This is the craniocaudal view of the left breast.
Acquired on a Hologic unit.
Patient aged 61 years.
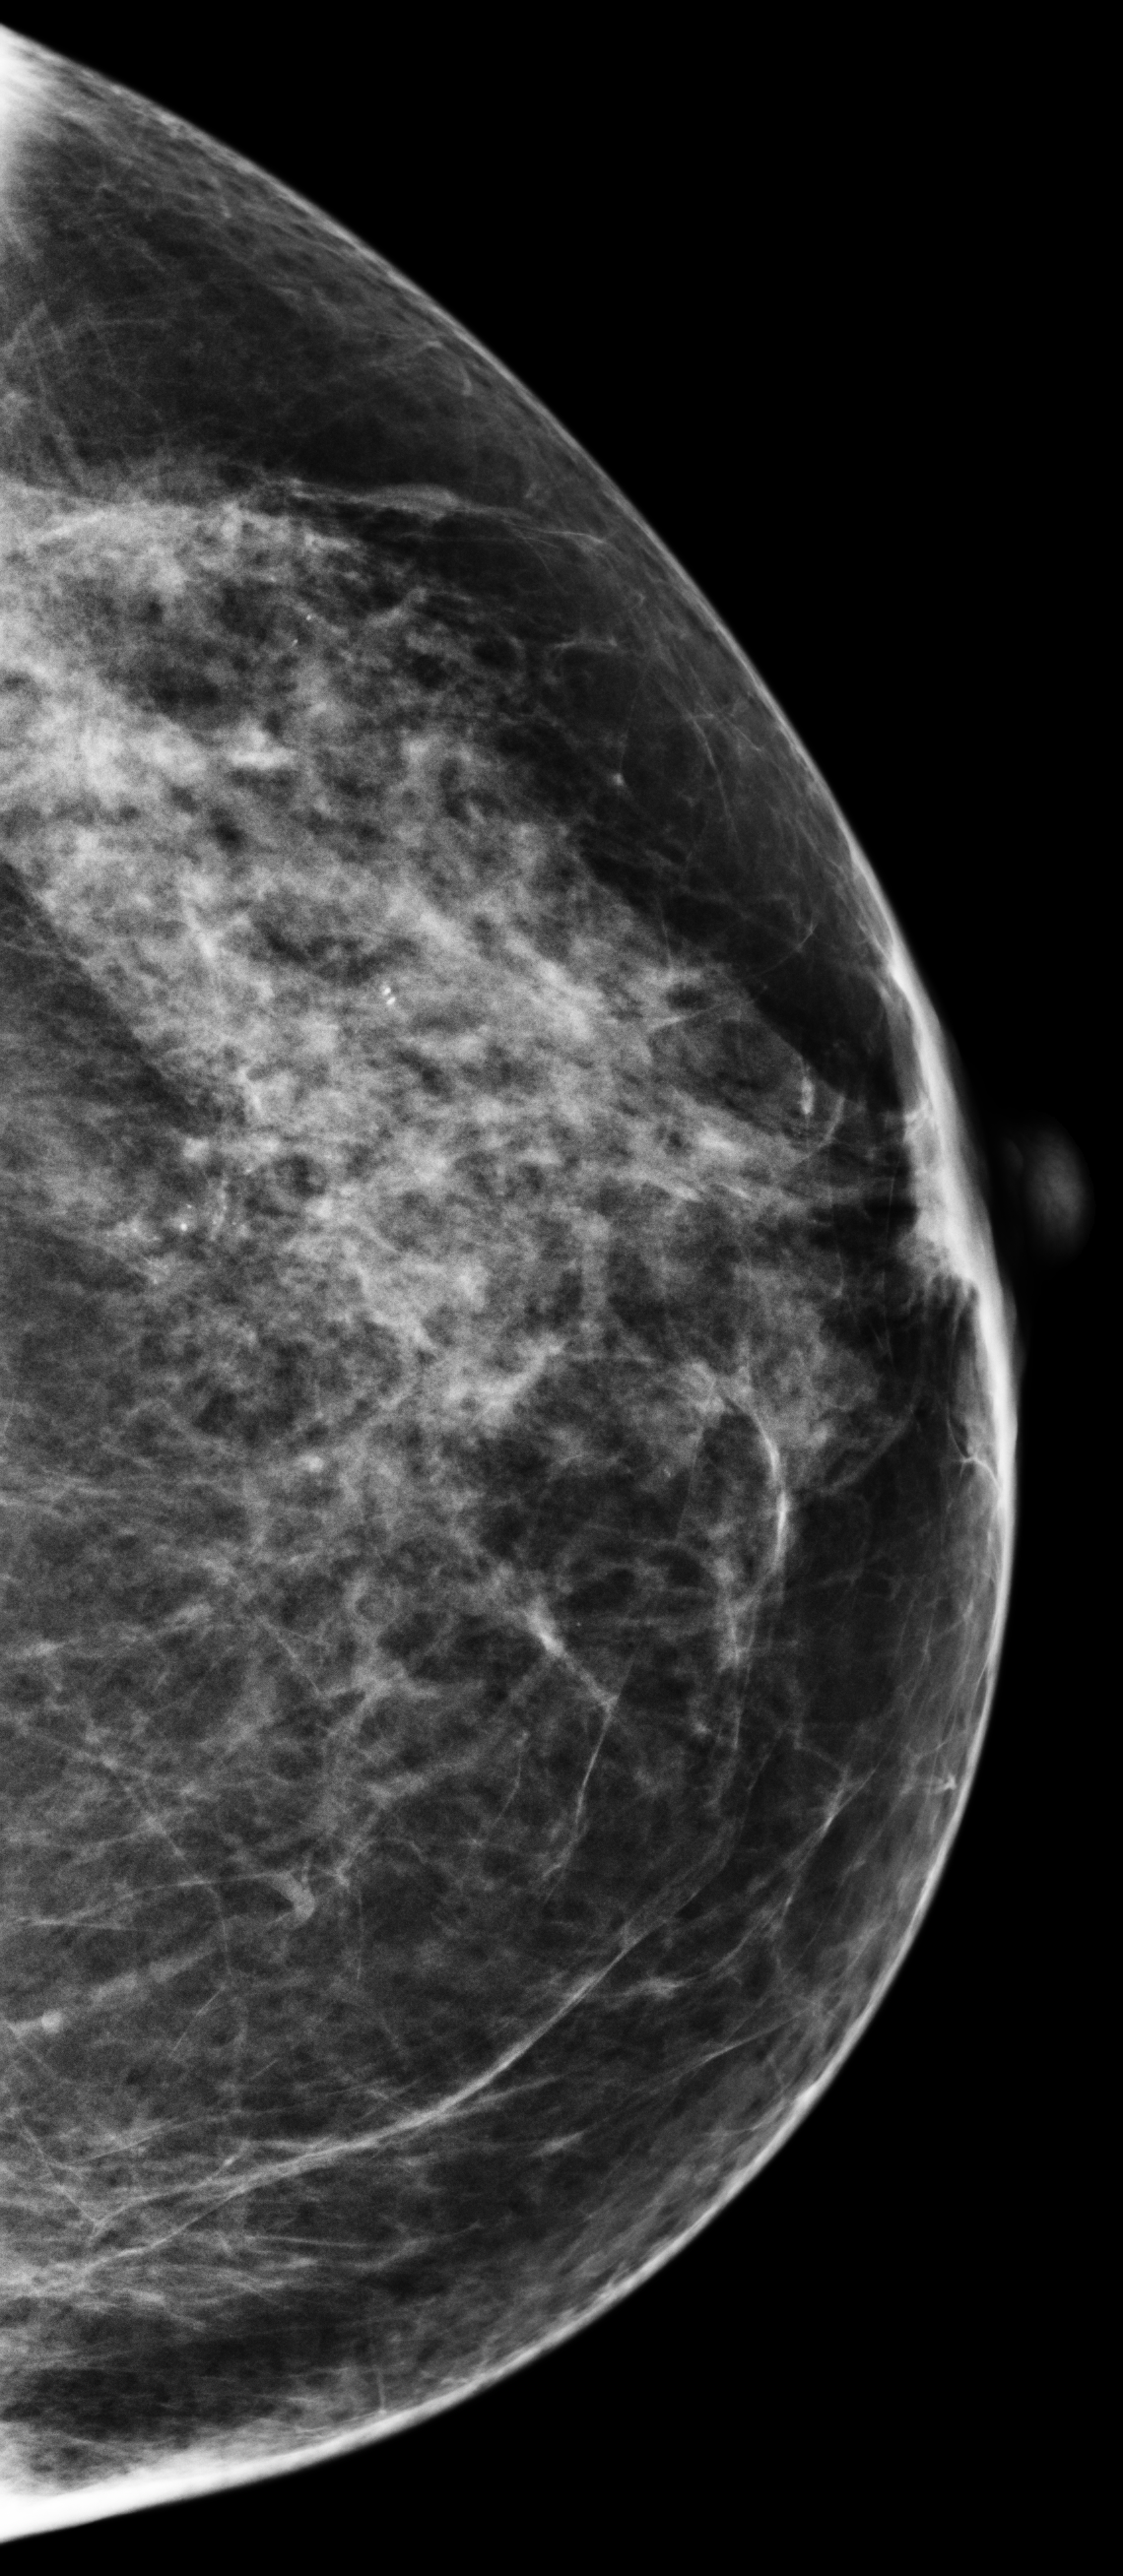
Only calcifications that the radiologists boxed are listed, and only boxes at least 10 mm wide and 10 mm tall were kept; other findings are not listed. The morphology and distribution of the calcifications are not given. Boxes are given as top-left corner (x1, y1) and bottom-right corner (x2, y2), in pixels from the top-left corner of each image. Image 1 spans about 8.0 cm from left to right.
Marked microcalcifications in image 1: (x1=76, y1=1122, x2=294, y2=1283)
Box size (width x height): about 15 x 11 mm
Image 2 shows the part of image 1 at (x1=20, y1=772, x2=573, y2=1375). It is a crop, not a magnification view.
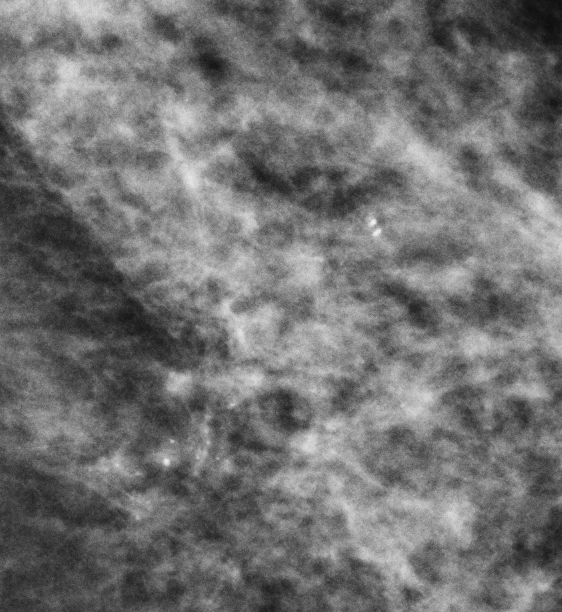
Marked microcalcifications in image 2: (x1=57, y1=355, x2=278, y2=519)